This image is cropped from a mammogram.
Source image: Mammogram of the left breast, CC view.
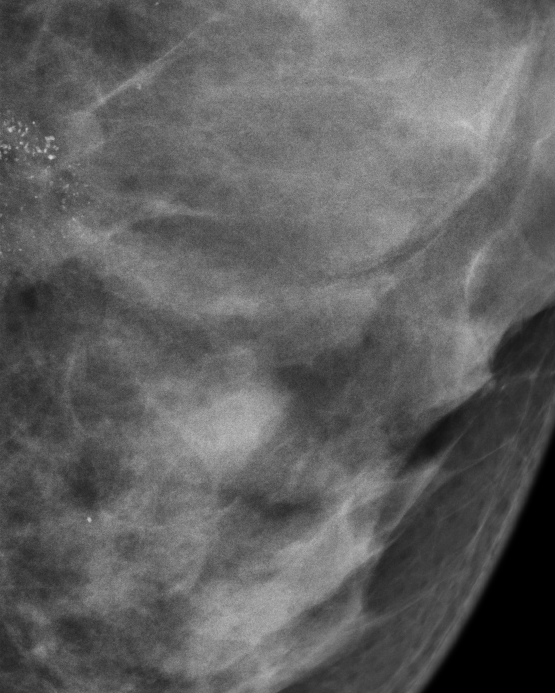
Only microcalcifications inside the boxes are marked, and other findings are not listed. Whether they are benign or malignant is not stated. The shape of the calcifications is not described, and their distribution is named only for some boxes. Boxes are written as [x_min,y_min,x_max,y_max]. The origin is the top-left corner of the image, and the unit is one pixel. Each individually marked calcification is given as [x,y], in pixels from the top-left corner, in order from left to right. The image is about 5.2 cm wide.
Marked: a microcalcification cluster, at [1,93,107,270].
Size of the box: about 10 x 17 mm (width x height).
The radiologists marked 36 calcifications individually, at [9,147], [9,249], [10,129], [17,147], [17,159], [19,123], [19,130], [20,249], [21,143], [21,208], [23,134], [25,147], [26,129], [31,176], [33,236], [34,122], [36,196], [39,150], [45,150], [47,146], [51,138], [51,157], [51,182], [57,148], [63,201], [64,207], [64,236], [67,185], [69,166], [73,219], [74,174], [74,194], [76,183], [78,164], [85,185], [88,202].